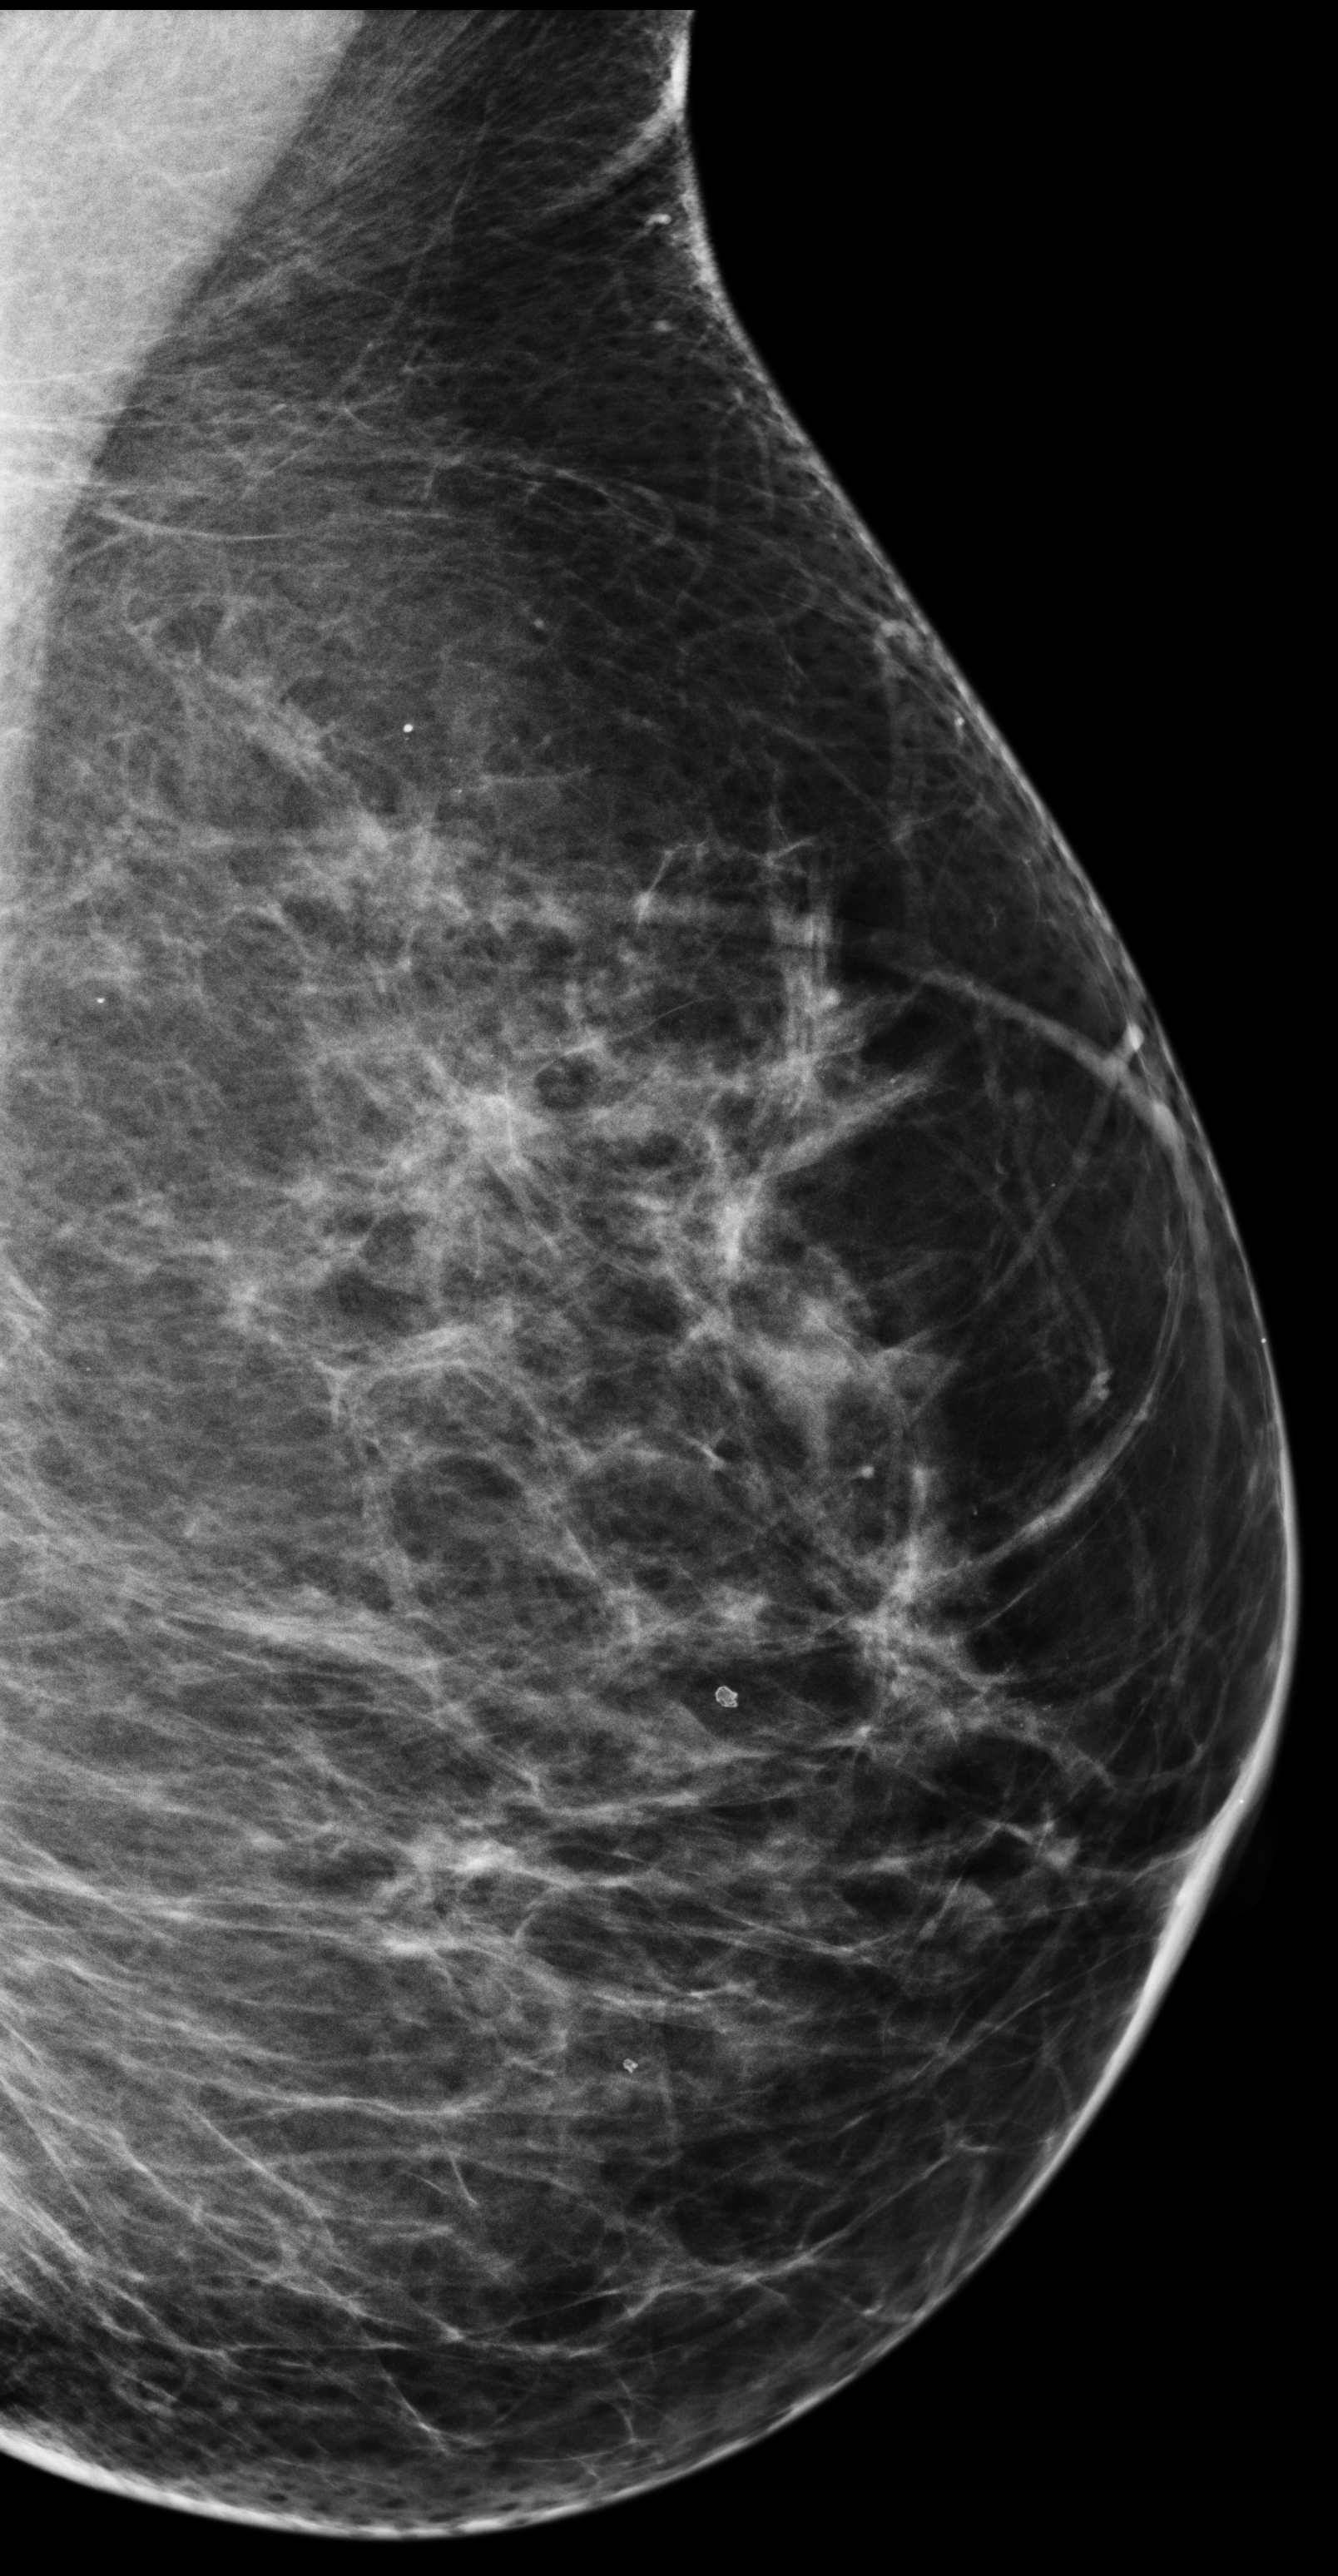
Mammogram of the left breast, mediolateral oblique (MLO) view.
Mammography unit: Hologic.
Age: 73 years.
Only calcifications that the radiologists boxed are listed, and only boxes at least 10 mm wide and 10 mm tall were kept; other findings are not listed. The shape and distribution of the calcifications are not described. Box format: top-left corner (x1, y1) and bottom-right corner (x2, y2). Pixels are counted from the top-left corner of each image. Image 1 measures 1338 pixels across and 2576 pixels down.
{"image": 1, "finding": "calcifications", "boxes": [{"x1": 742, "y1": 964, "x2": 879, "y2": 1124}, {"x1": 829, "y1": 1517, "x2": 1102, "y2": 1772}]}
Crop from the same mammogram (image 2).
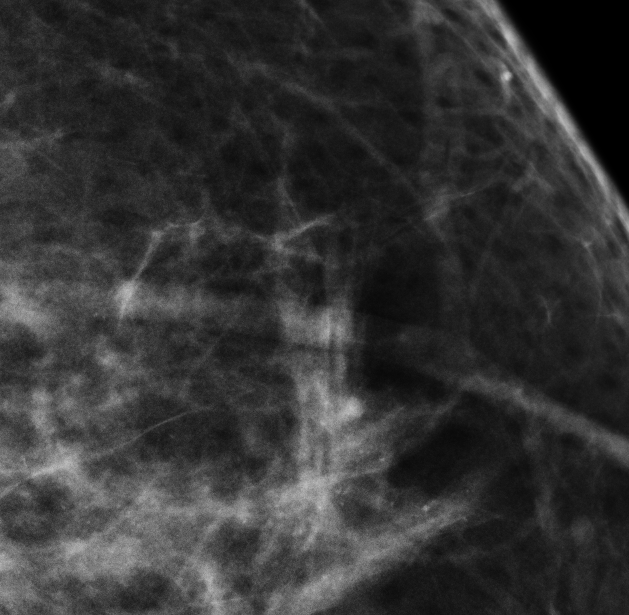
{"image": 2, "finding": "calcifications", "boxes": [{"x1": 245, "y1": 368, "x2": 409, "y2": 560}]}
{"image": 2, "shows_boxes_of_image_1": "first"}
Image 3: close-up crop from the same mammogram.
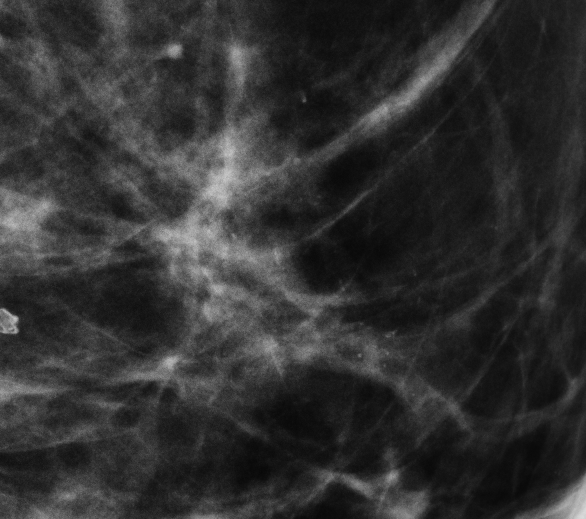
{"image": 3, "finding": "calcifications", "boxes": [{"x1": 128, "y1": 105, "x2": 456, "y2": 412}]}
{"image": 3, "shows_boxes_of_image_1": "second"}